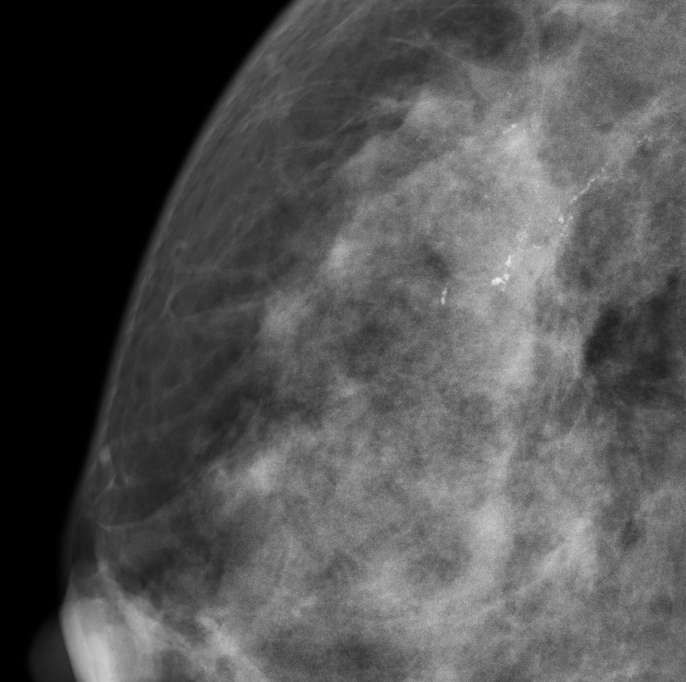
This image is cropped from a mammogram.
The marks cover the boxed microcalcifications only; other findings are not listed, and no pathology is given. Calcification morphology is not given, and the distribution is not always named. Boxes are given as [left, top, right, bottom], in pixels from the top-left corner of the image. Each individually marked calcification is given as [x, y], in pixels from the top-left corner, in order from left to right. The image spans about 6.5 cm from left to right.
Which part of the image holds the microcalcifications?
Microcalcifications are marked (one box): [419, 108, 660, 319].
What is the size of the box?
Size of the box: about 23 x 20 mm (width x height).
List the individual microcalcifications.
The radiologists marked 19 calcifications individually, at [443, 301], [444, 292], [486, 196], [497, 280], [503, 290], [504, 132], [507, 275], [508, 262], [513, 126], [524, 131], [534, 246], [537, 186], [560, 219], [561, 234], [571, 217], [574, 198], [583, 191], [592, 180], [602, 169].